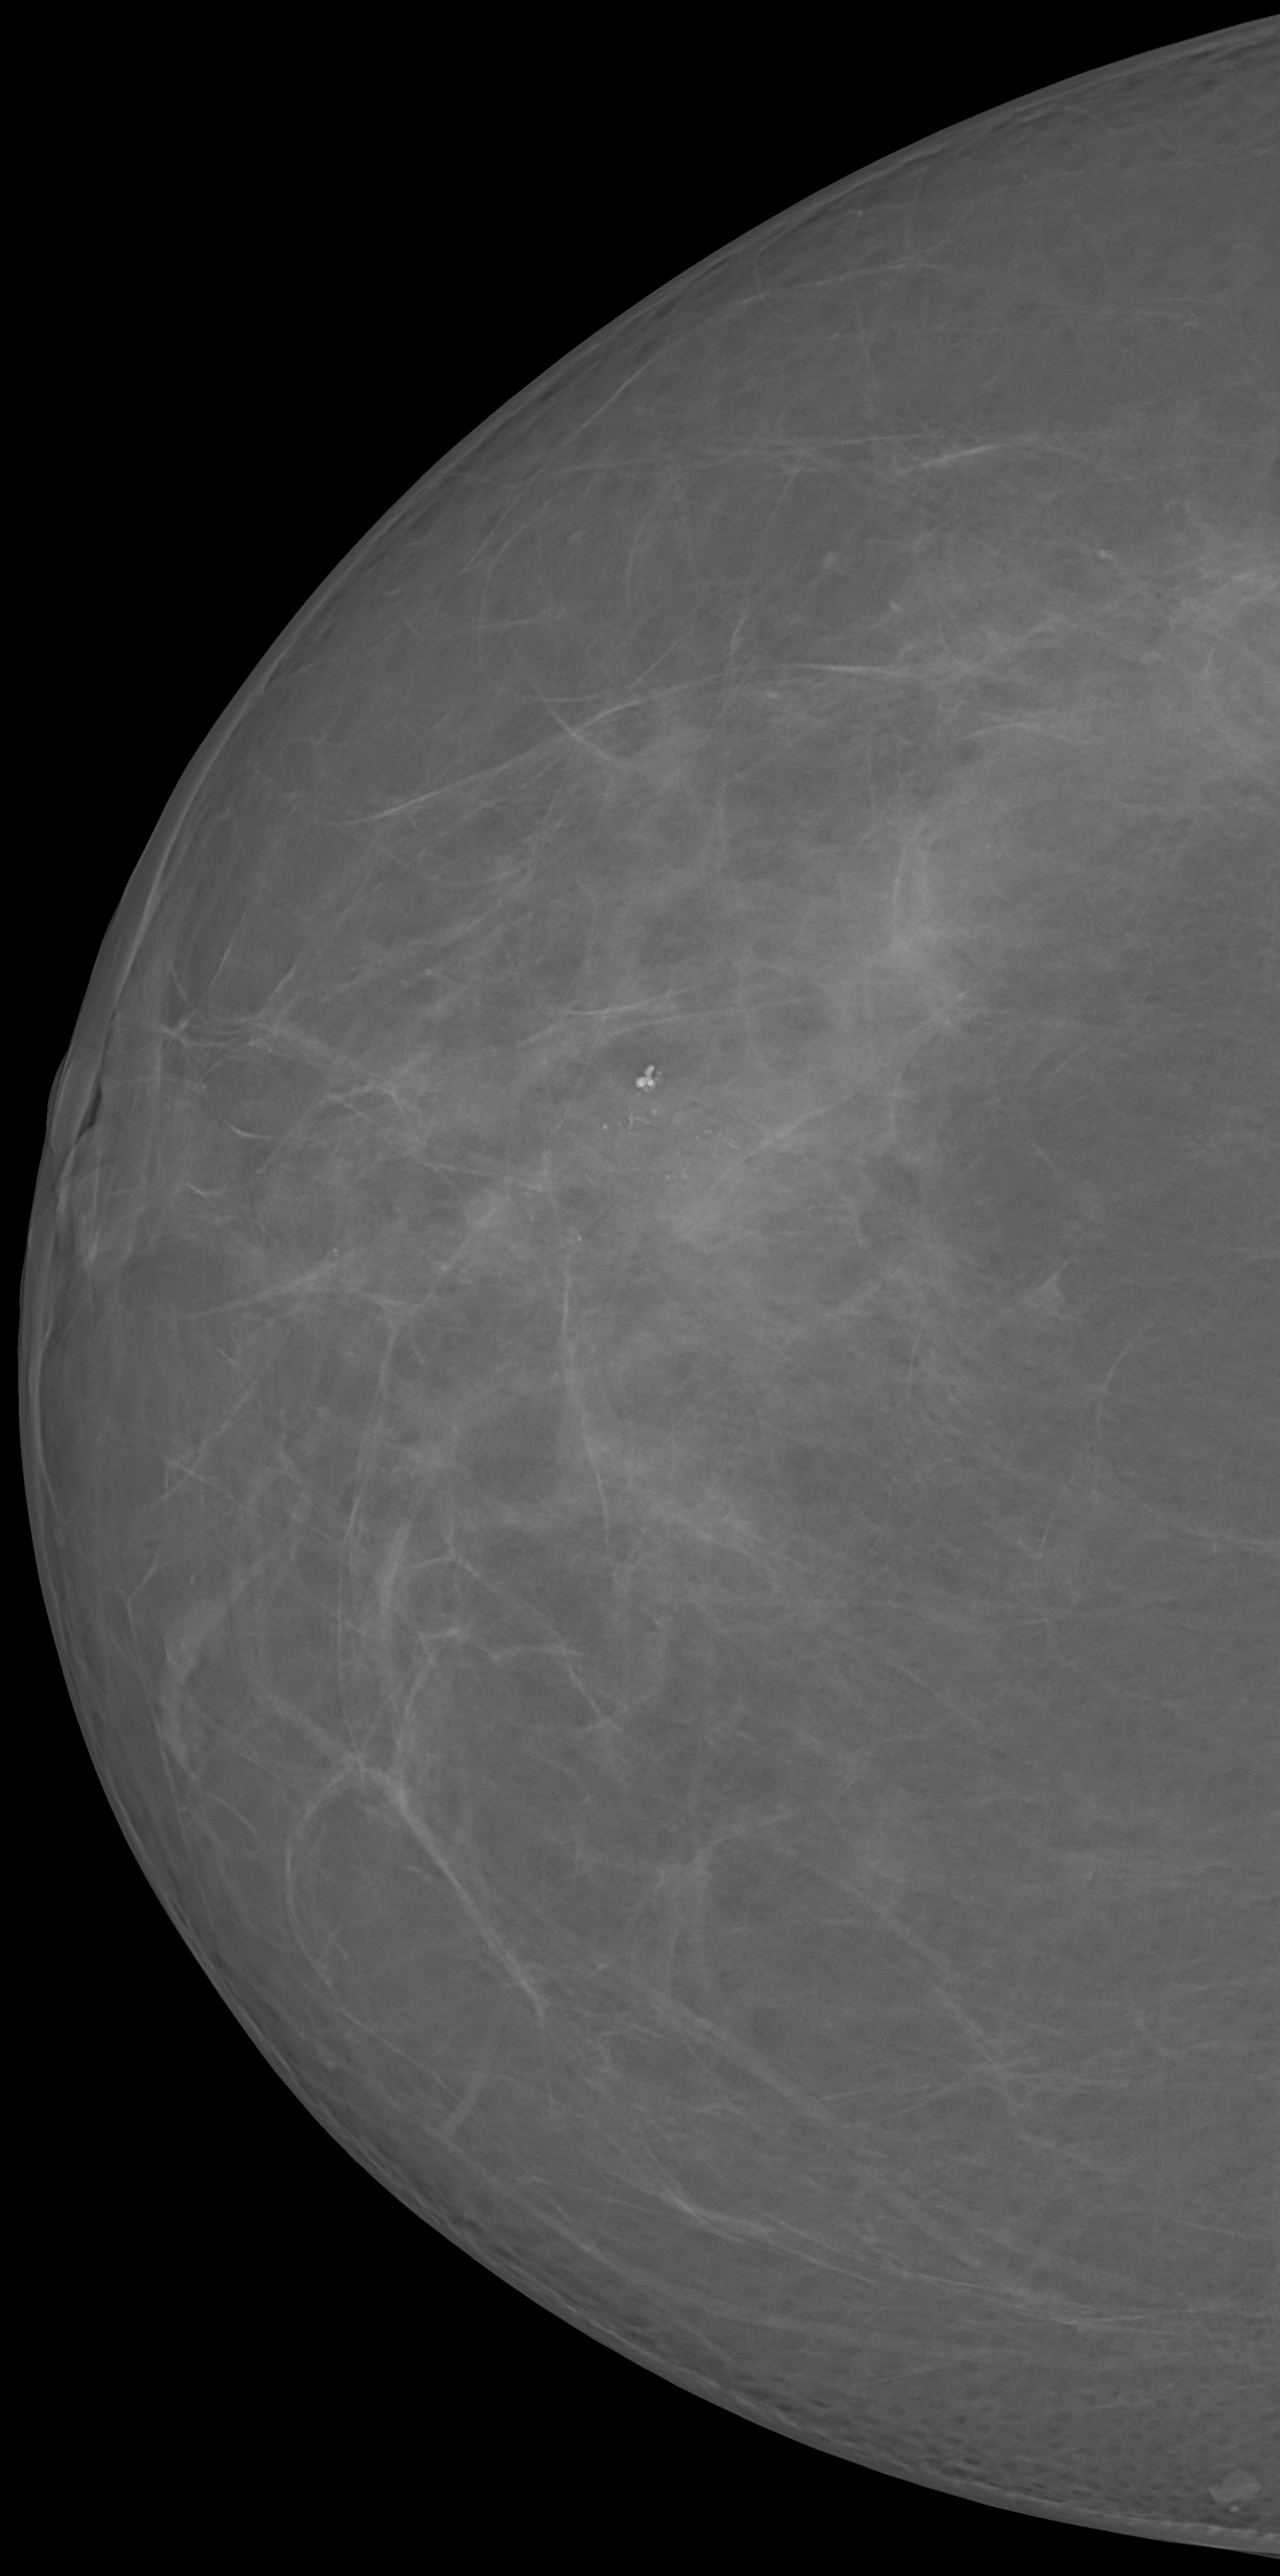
This is the craniocaudal view of the right breast.
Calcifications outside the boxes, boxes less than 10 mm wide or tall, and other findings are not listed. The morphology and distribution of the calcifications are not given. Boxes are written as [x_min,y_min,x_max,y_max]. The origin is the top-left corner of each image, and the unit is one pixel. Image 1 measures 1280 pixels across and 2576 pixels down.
Marked microcalcifications in image 1: [575,1063,752,1207]
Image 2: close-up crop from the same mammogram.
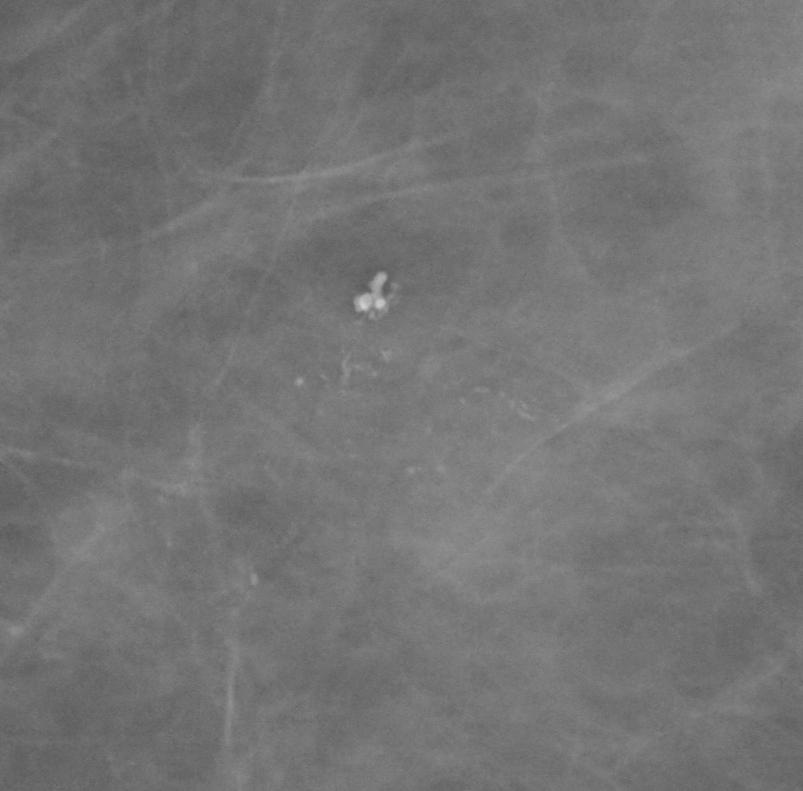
Marked microcalcifications in image 2: [247,268,559,524]